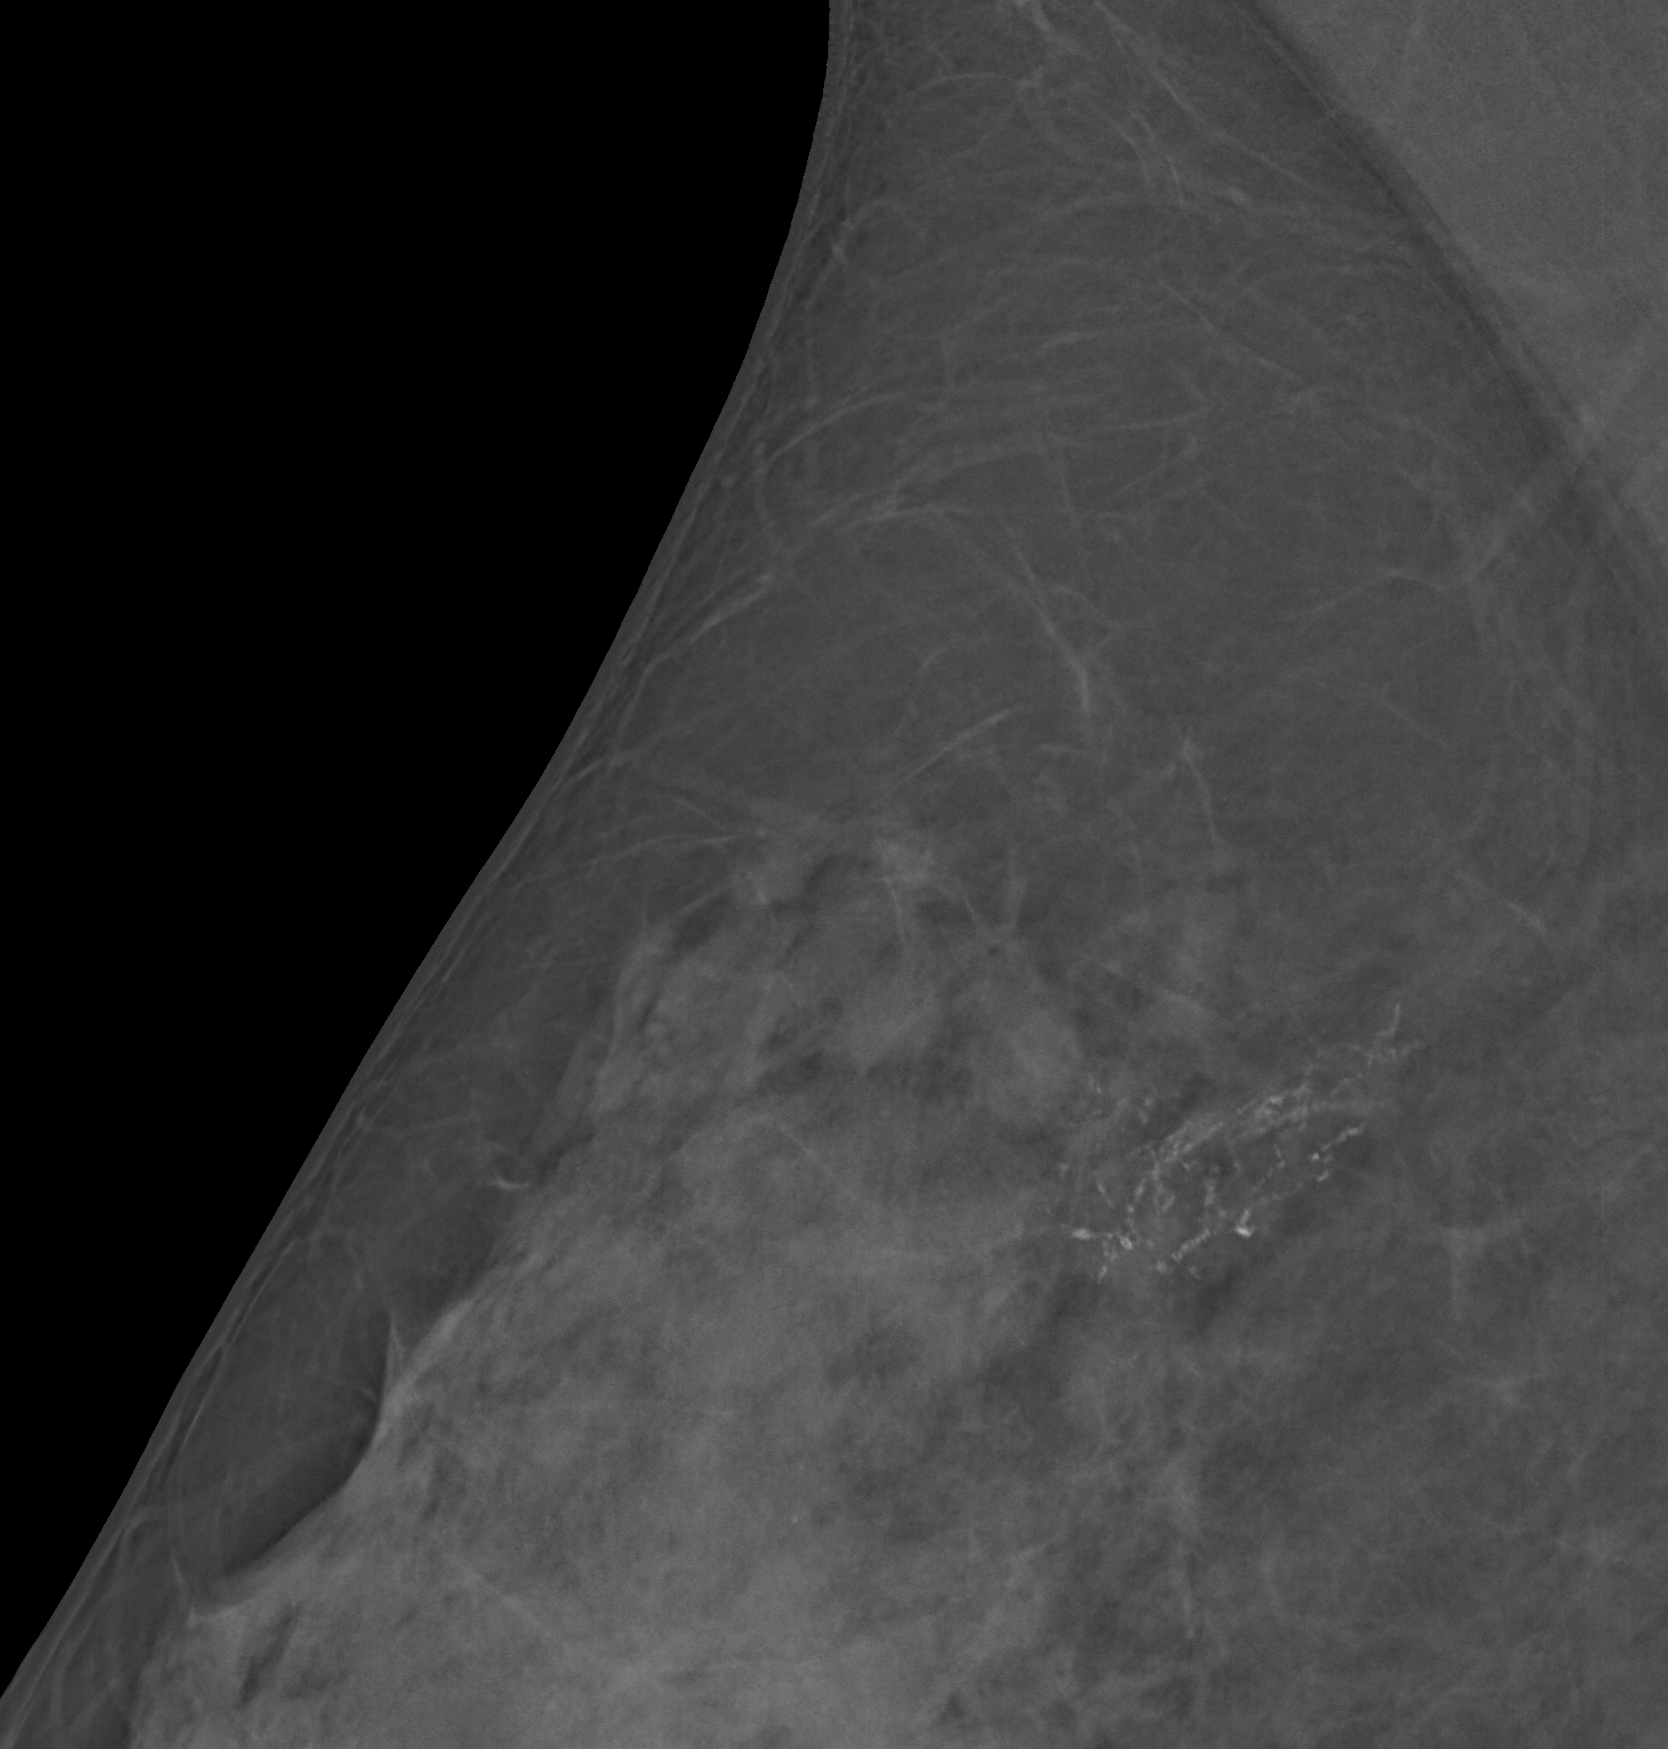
Part of a mammogram, cropped from the full view.
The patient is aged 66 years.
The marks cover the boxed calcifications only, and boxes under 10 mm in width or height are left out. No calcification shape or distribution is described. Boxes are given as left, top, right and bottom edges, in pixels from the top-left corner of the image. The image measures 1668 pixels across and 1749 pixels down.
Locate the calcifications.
Marked: calcifications, at (left=999, top=982, right=1431, bottom=1320).